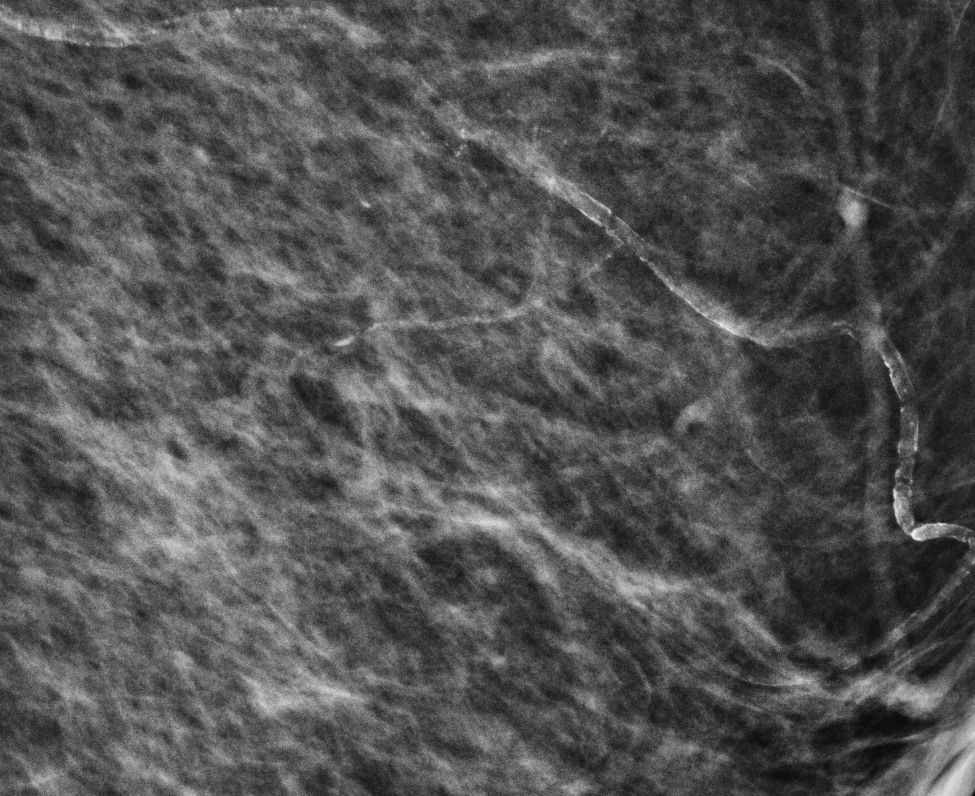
Part of a mammogram, cropped from the full view.
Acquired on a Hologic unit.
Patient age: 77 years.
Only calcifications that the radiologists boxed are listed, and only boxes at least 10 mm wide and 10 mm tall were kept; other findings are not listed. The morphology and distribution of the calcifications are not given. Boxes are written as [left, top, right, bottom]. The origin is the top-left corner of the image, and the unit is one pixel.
Marked: microcalcifications, at [419, 62, 626, 226].